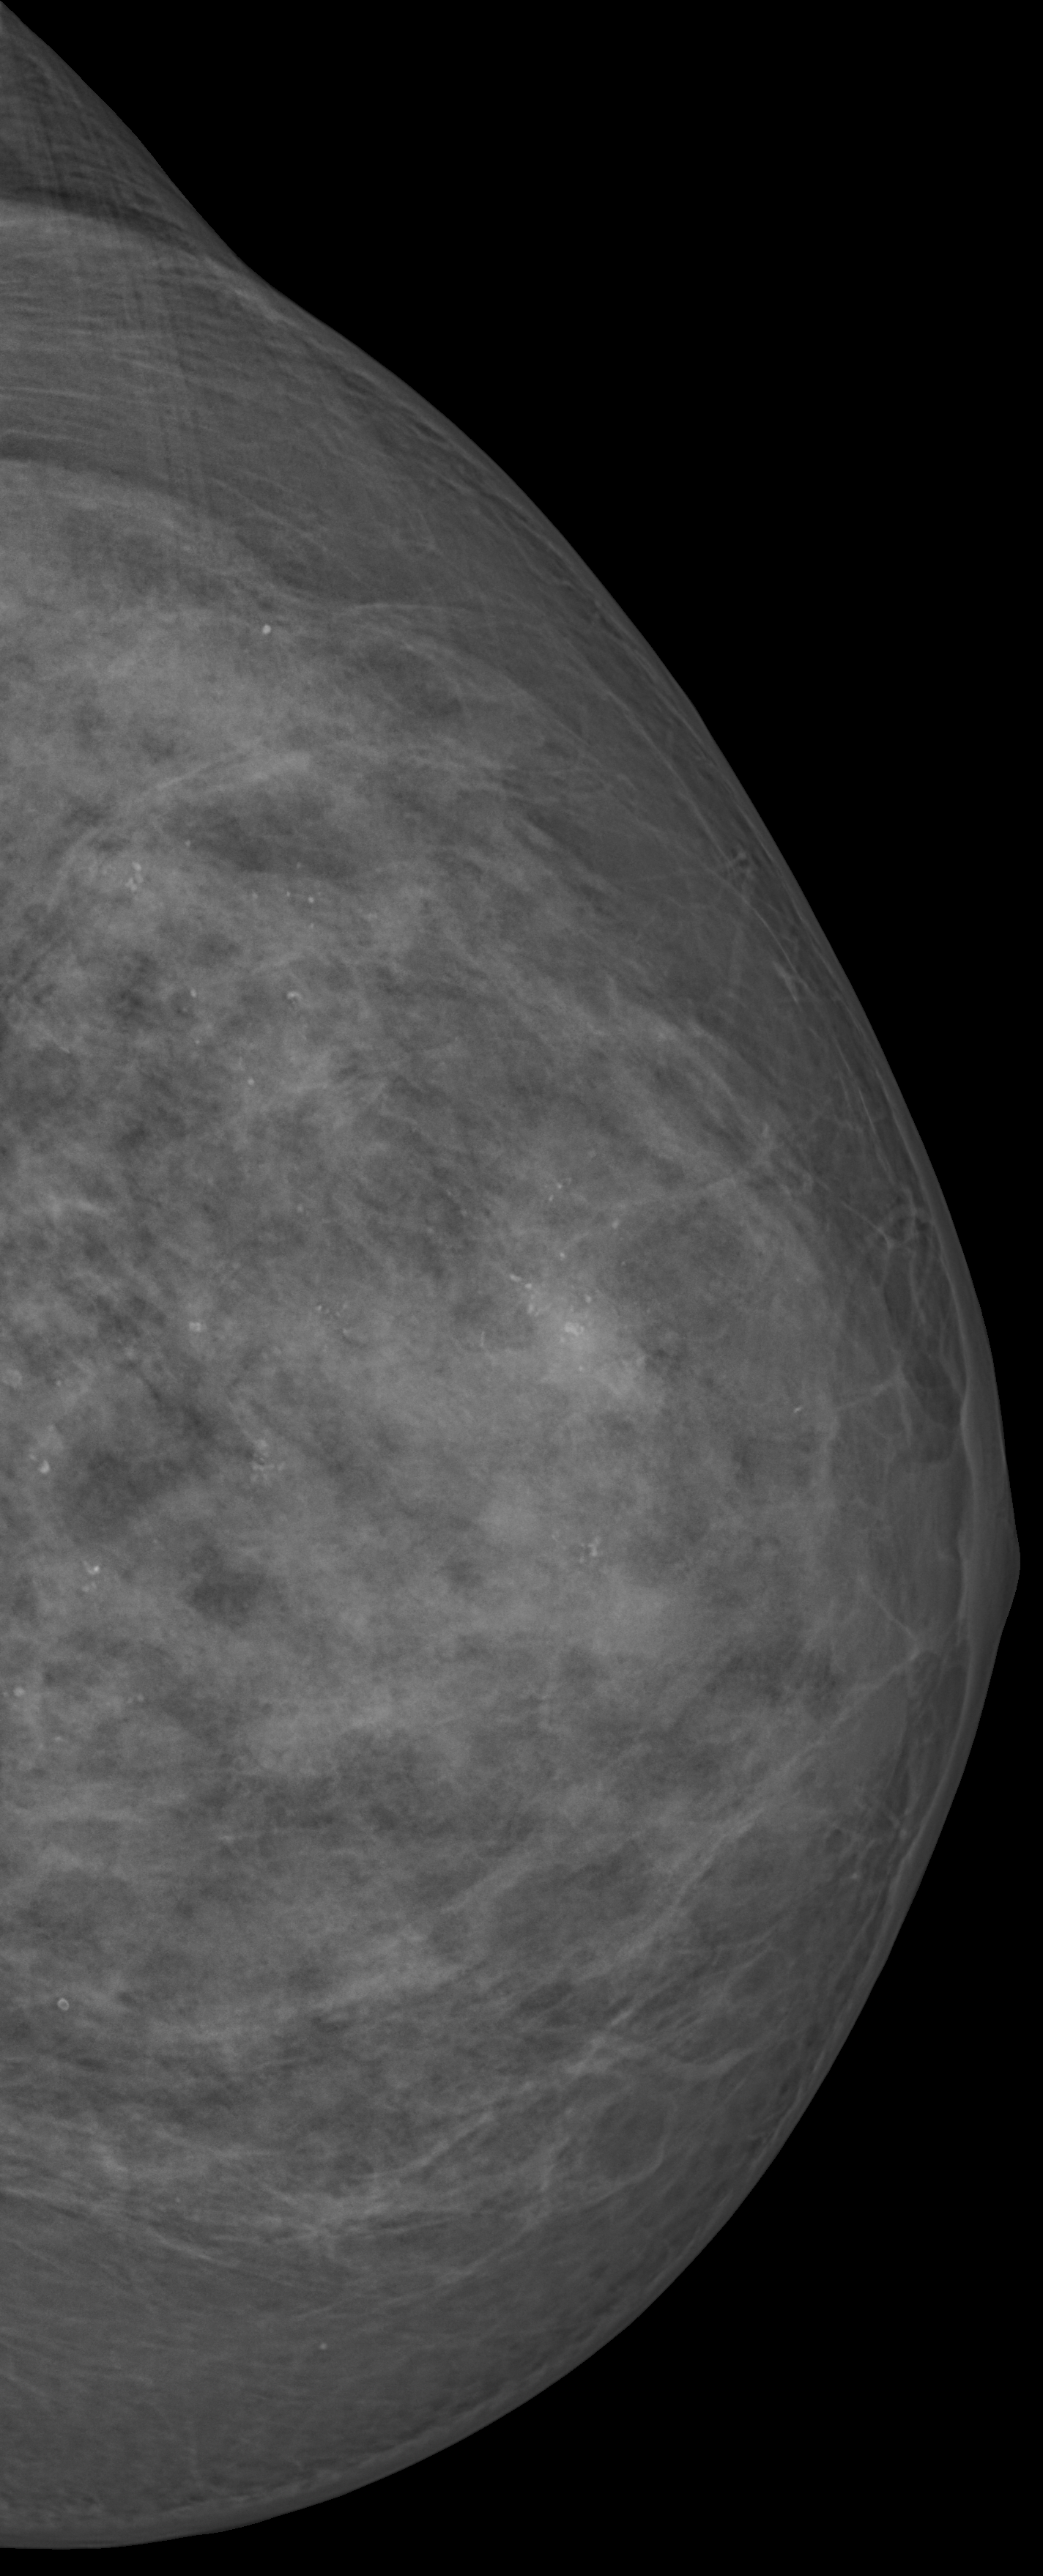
This is the craniocaudal view of the left breast.
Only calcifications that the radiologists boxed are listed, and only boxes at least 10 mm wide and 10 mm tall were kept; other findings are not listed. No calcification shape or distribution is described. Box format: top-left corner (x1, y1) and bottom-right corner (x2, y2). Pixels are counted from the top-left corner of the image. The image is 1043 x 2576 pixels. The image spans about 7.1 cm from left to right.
Microcalcifications are marked (one box): (x1=1, y1=773, x2=787, y2=1753).
The box measures about 54 x 67 mm (width x height).